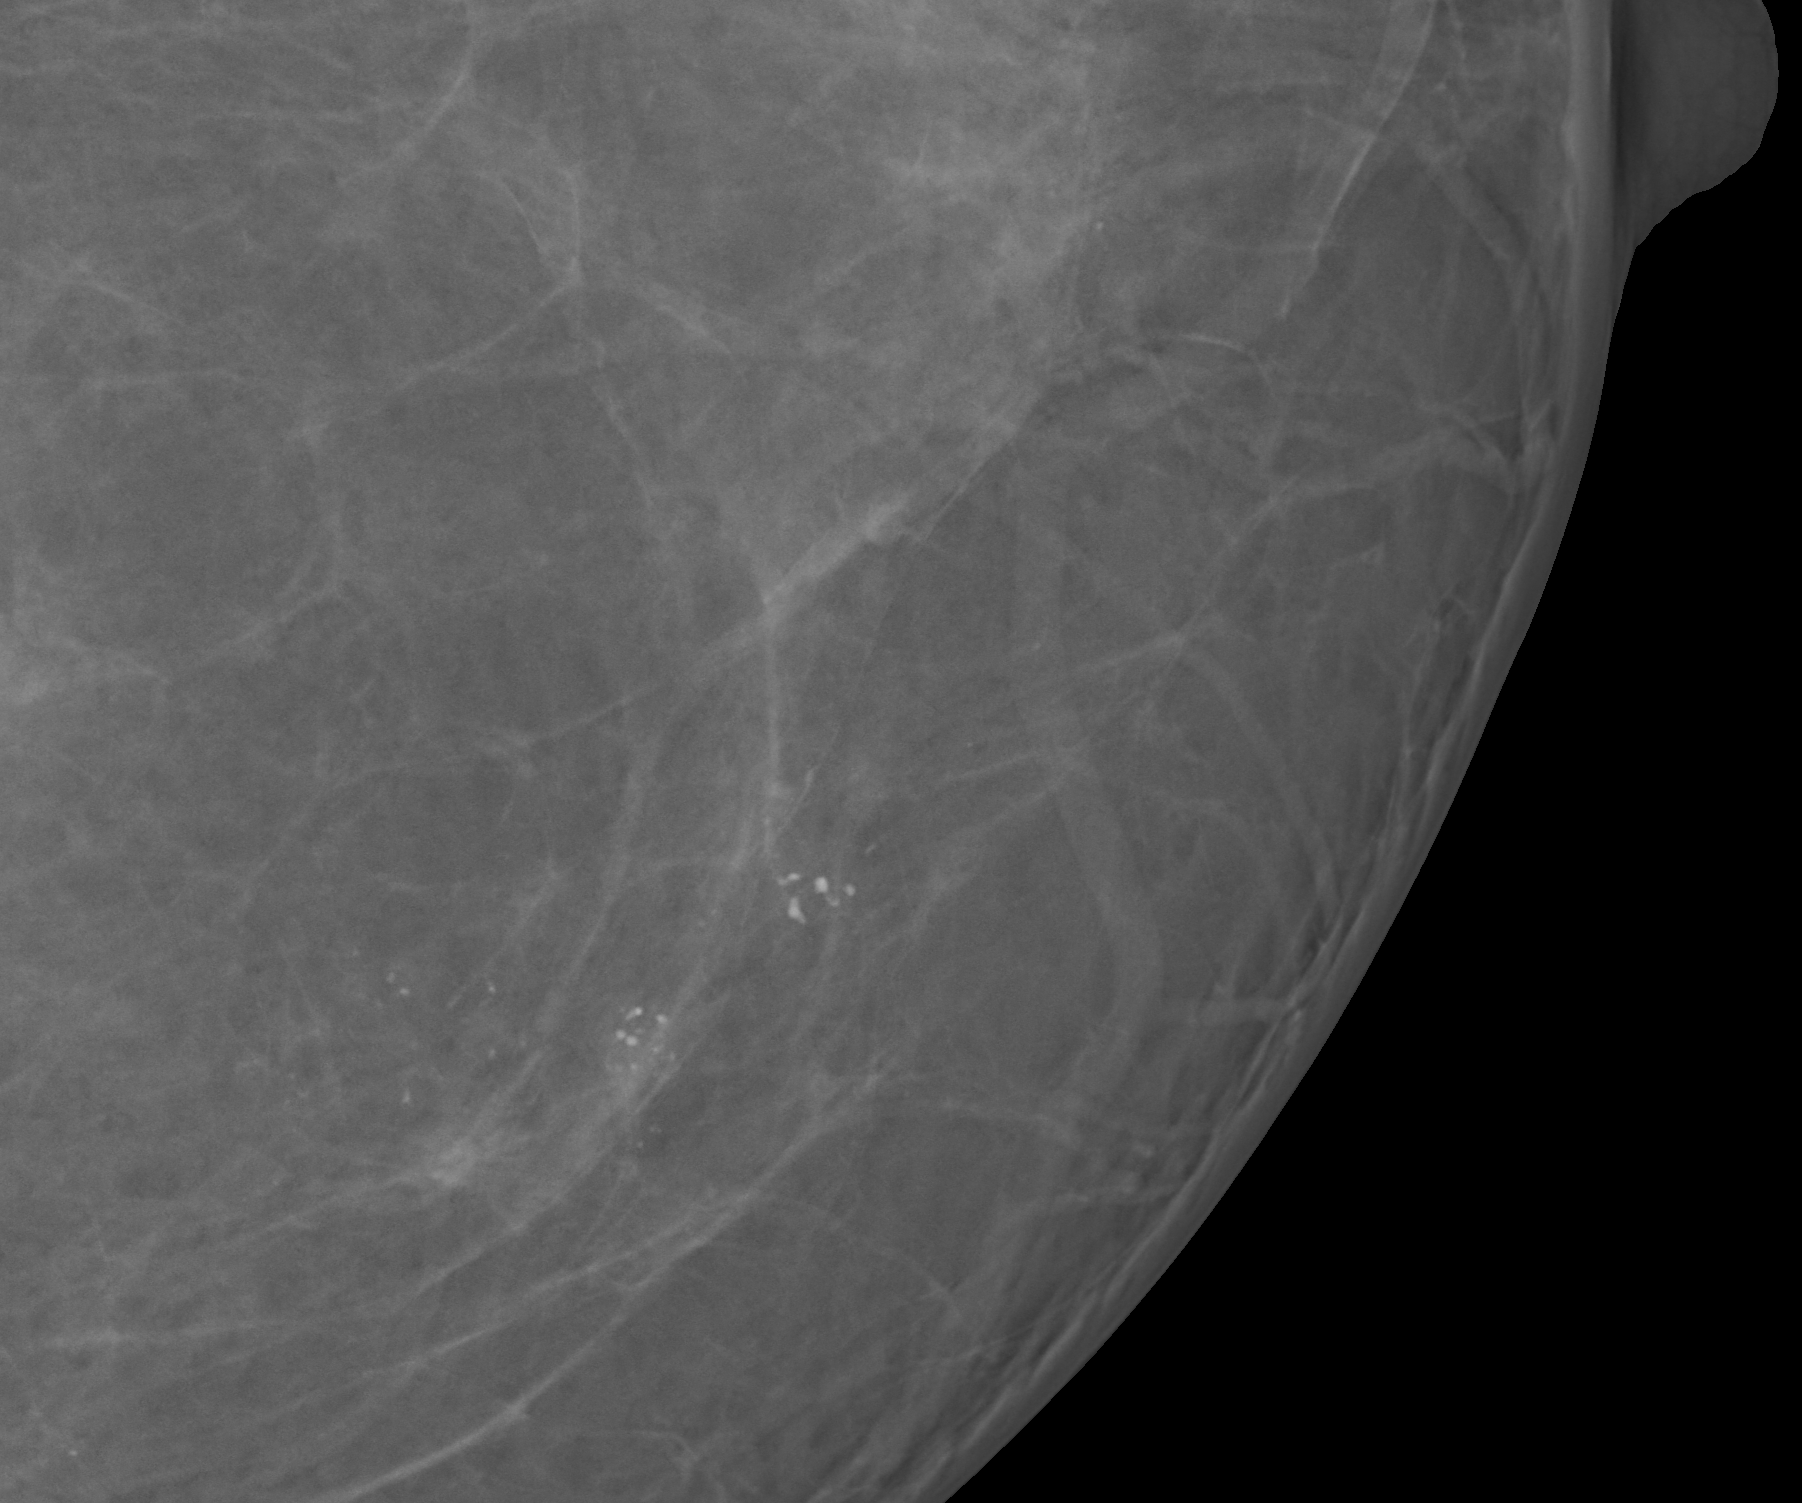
Close-up crop from a mammogram.
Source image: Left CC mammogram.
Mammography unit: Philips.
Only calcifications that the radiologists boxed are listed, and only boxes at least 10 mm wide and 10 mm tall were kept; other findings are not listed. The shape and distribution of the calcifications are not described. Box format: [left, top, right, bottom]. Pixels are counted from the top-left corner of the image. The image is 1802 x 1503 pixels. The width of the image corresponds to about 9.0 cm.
{"finding": "microcalcifications", "boxes": [[278, 853, 902, 1230]], "box_sizes": ["31 x 19 mm"]}